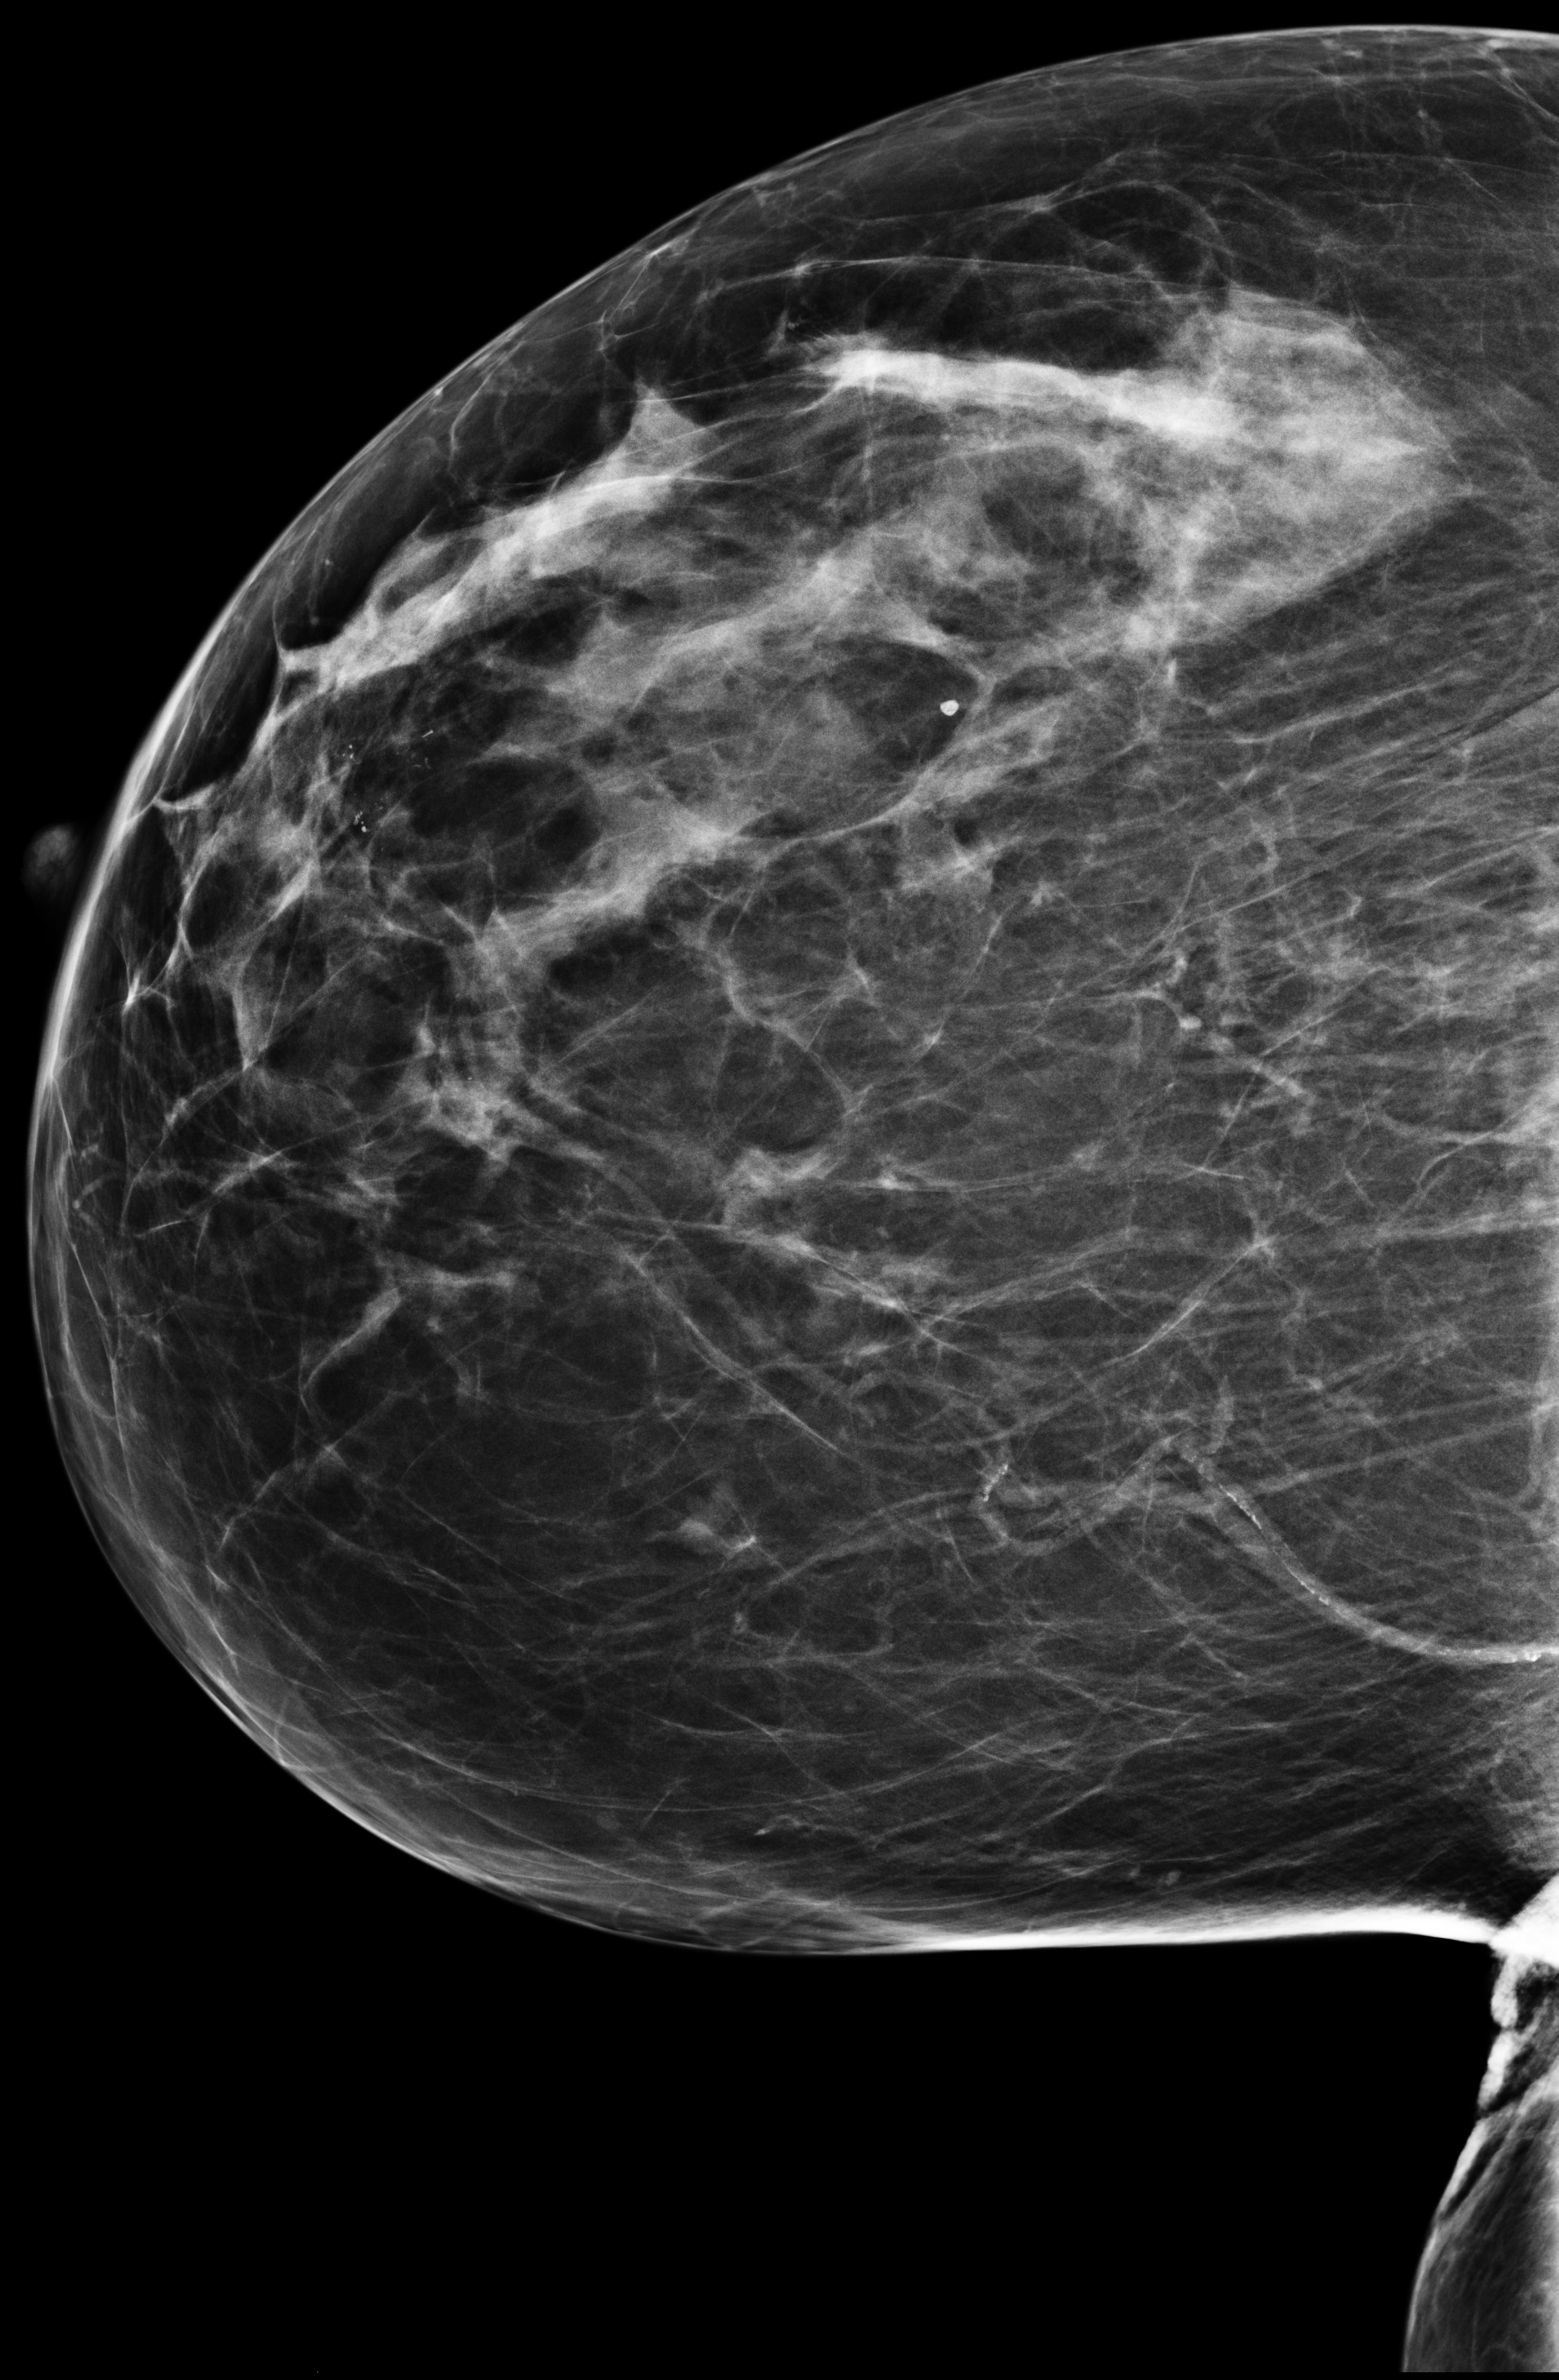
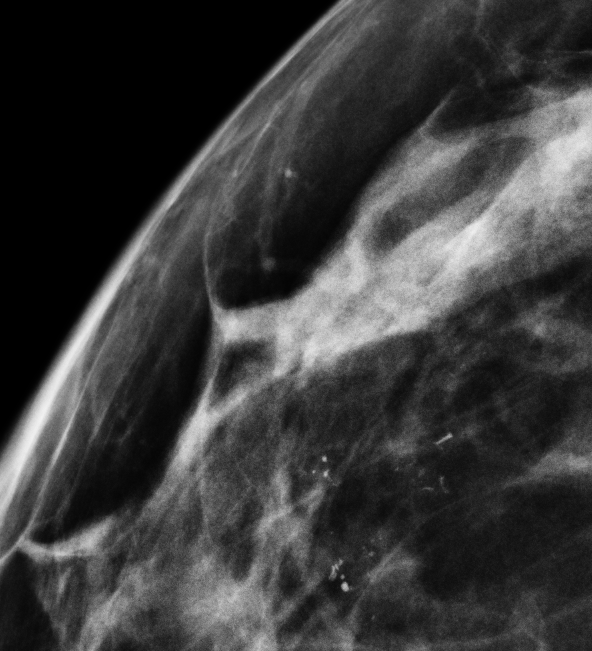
Right CC mammogram.
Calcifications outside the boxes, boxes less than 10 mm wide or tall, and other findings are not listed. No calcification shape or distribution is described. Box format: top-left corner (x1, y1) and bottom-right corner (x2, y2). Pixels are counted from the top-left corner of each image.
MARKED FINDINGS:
Microcalcifications are marked in image 1 (one box): (x1=334, y1=712, x2=443, y2=848).
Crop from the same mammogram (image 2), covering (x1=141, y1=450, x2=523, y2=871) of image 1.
The radiologists marked microcalcifications in image 2: (x1=299, y1=406, x2=467, y2=616).